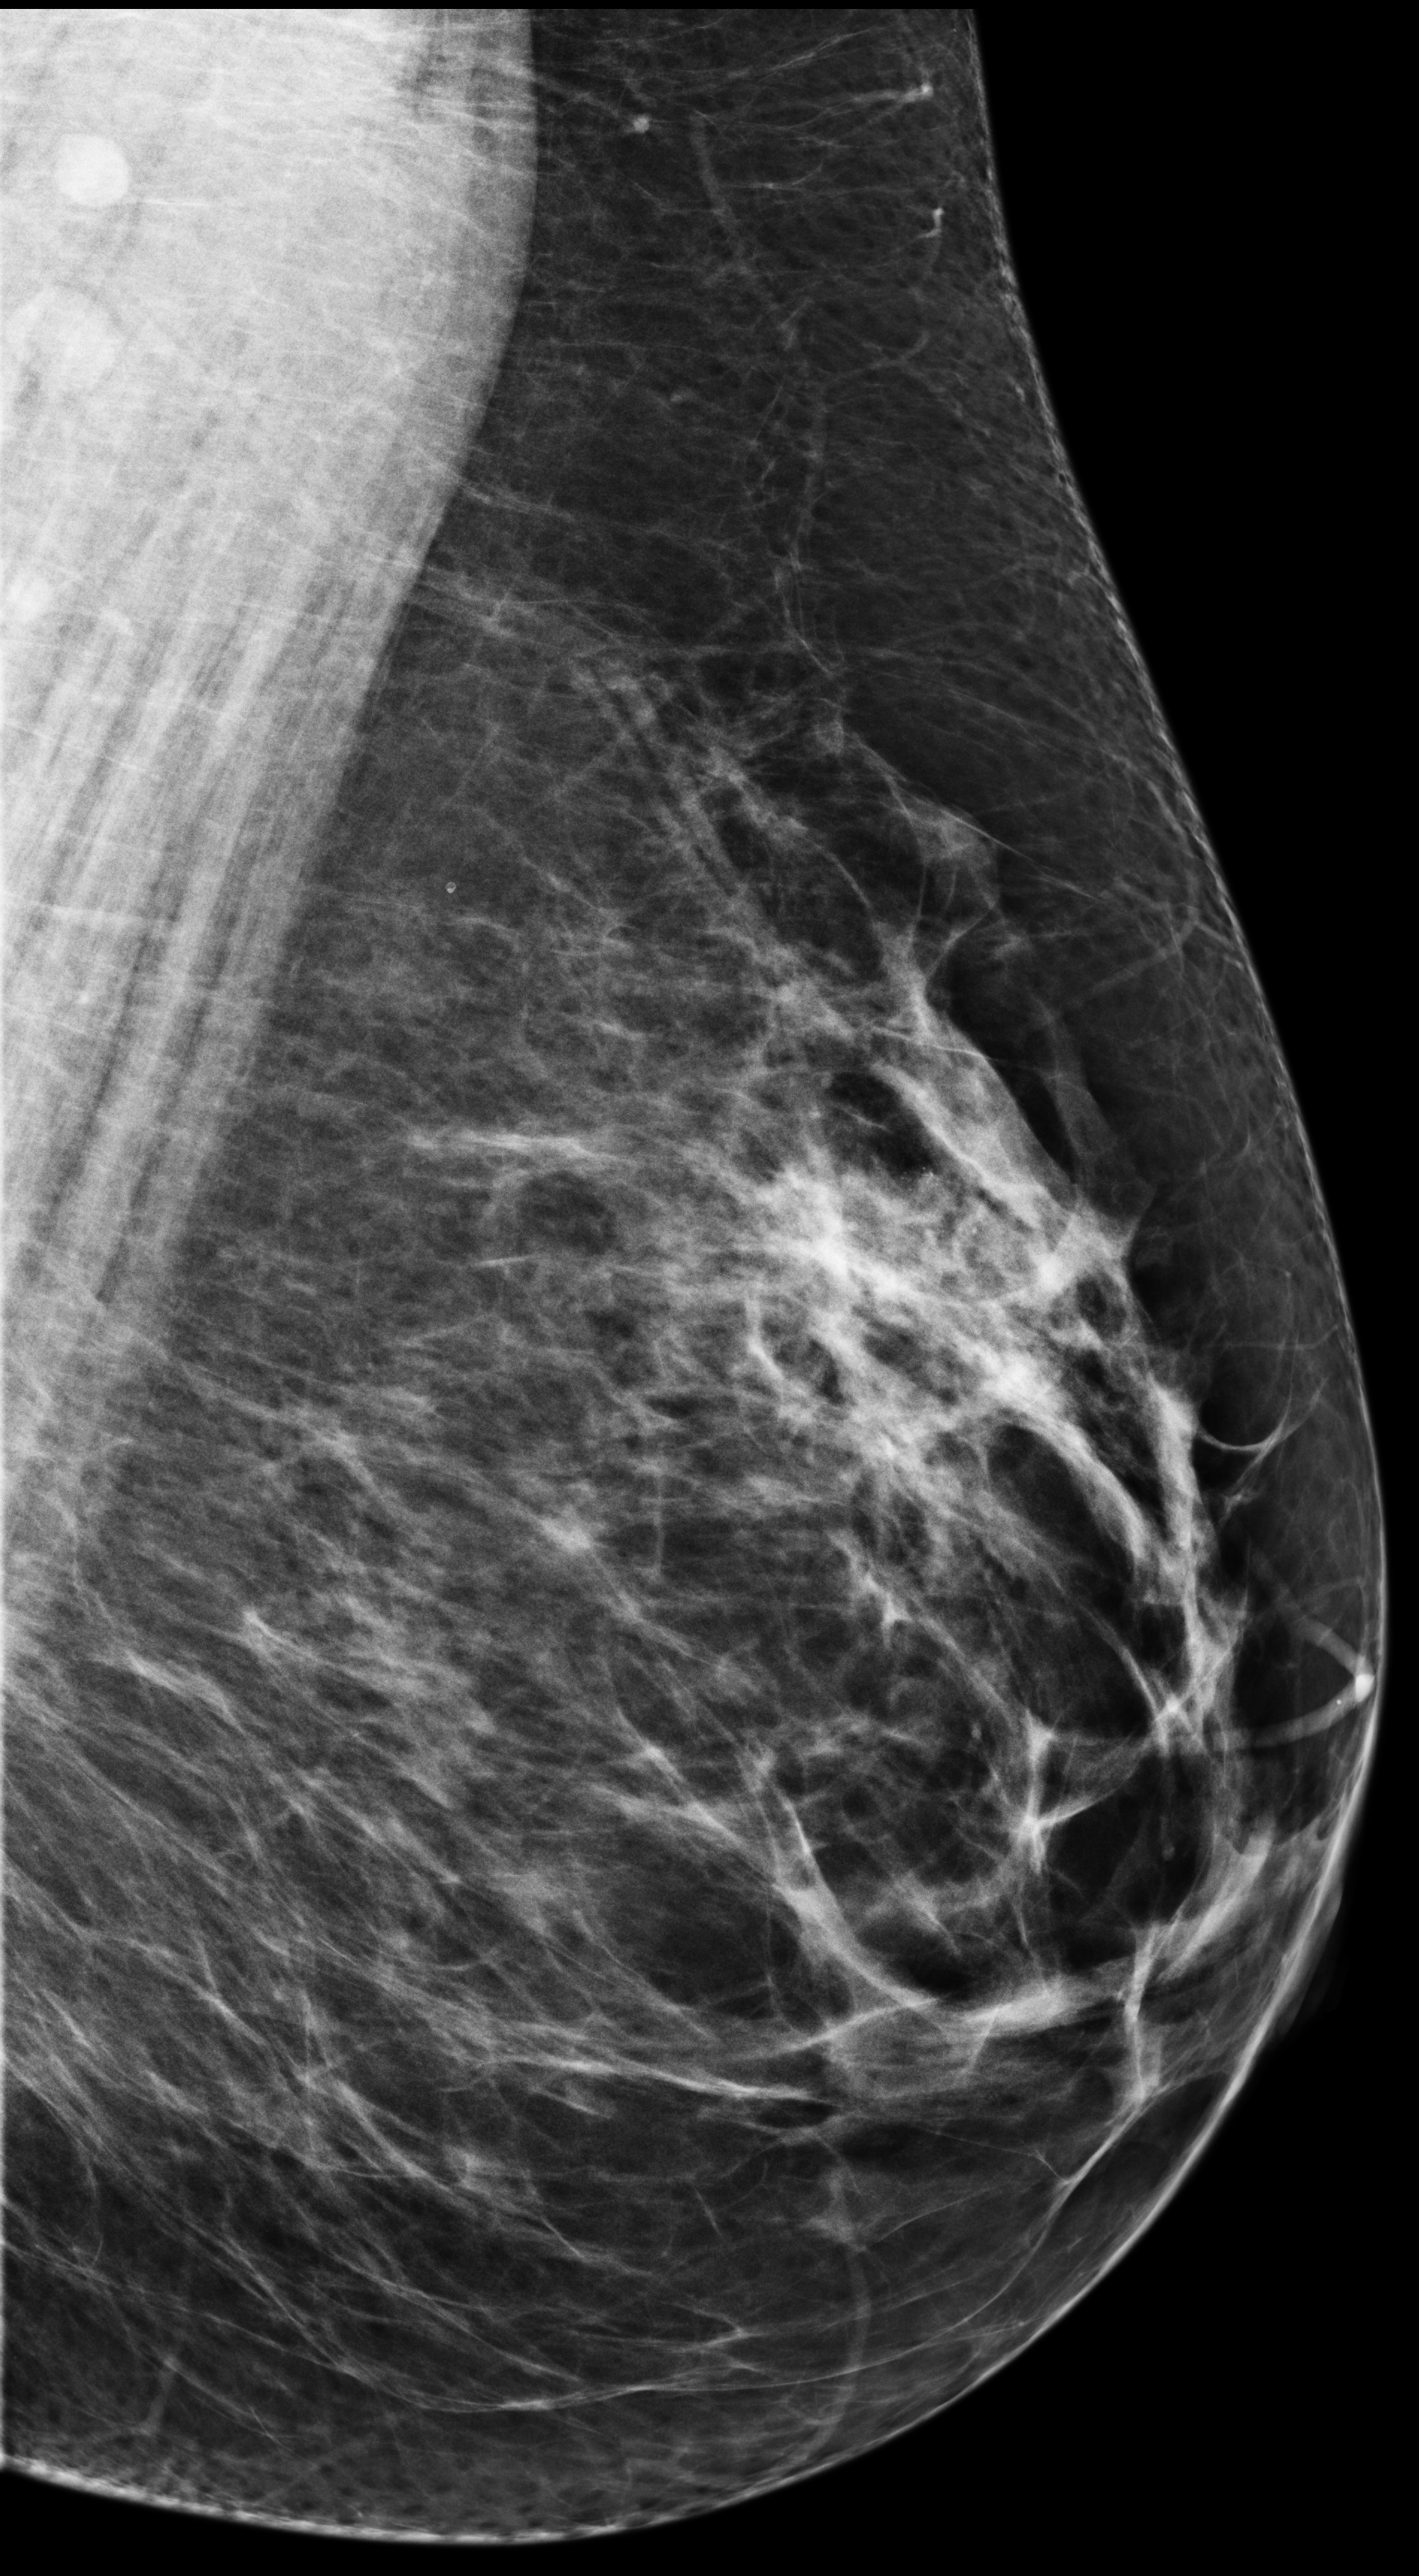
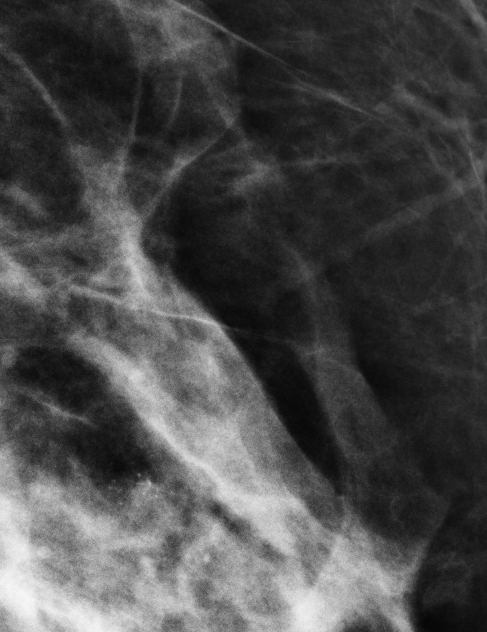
Digital mammography, left breast, mediolateral oblique (MLO) projection.
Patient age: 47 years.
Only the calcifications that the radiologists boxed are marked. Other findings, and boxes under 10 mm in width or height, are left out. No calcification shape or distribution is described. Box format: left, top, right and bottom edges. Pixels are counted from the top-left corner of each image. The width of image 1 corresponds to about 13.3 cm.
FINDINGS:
Microcalcifications are marked in image 1 (one box): (left=887, top=1130, right=1014, bottom=1256).
The box measures about 12 x 12 mm (width x height).
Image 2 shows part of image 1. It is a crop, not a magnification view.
The radiologists marked microcalcifications in image 2: (left=89, top=423, right=260, bottom=592).